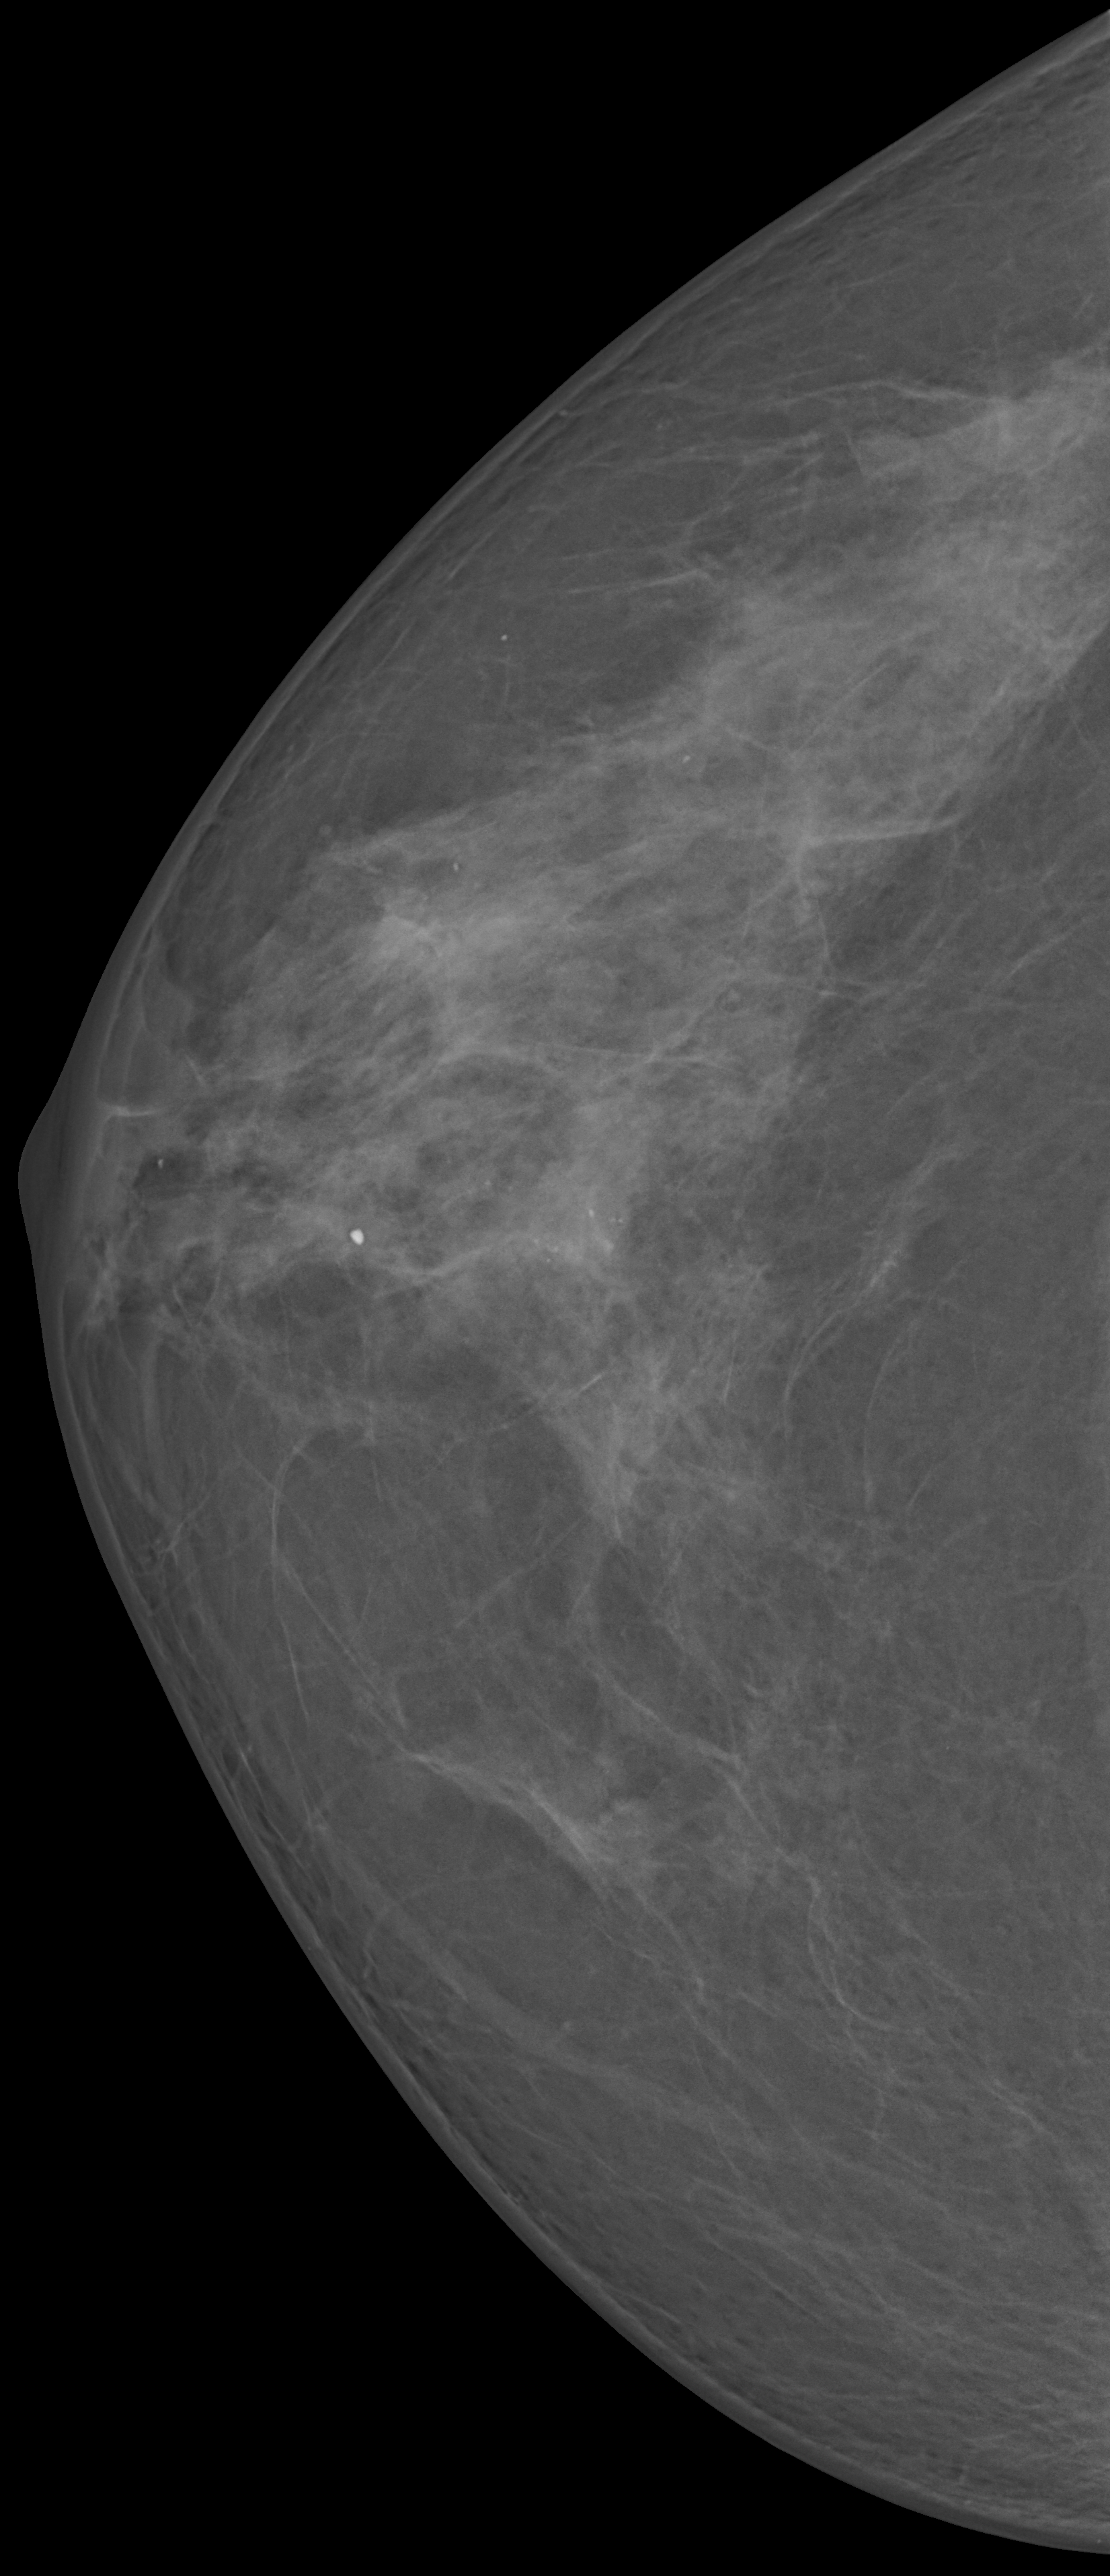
Digital mammography, right breast, CC projection.
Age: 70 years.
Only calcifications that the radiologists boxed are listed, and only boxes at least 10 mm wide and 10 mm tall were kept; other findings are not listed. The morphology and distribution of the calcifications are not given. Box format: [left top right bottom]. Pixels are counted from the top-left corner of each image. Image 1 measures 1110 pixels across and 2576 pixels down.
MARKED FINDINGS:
In image 1, one box marks calcifications, at [447 1145 910 1291].
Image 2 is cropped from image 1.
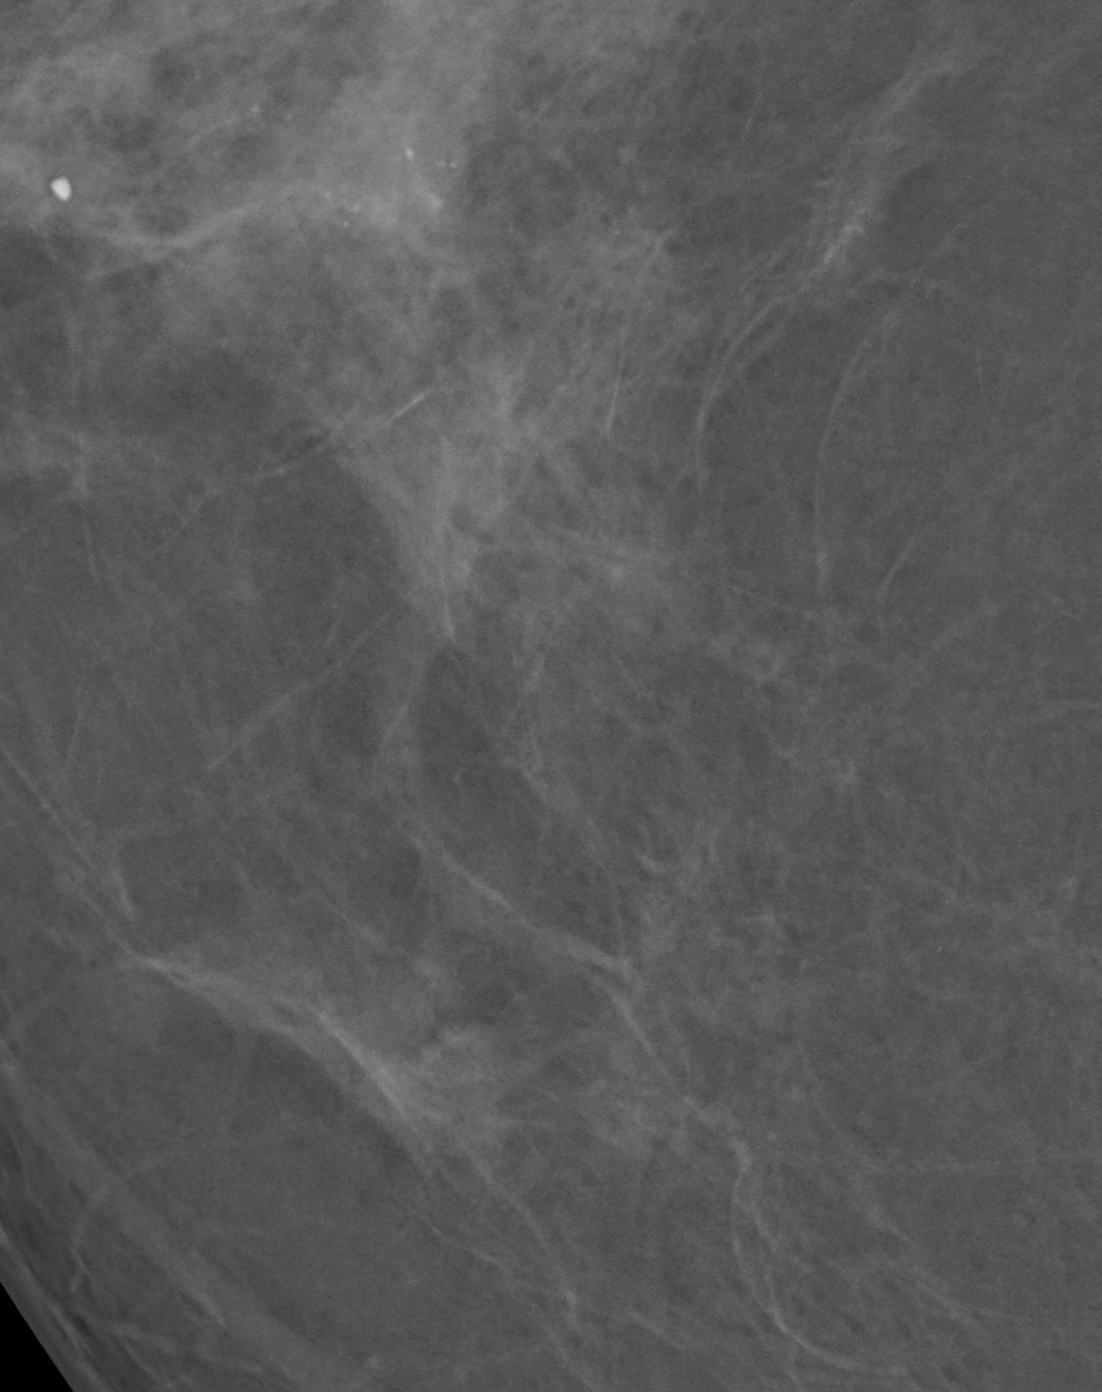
In image 2, one box marks calcifications, at [195 53 883 269].